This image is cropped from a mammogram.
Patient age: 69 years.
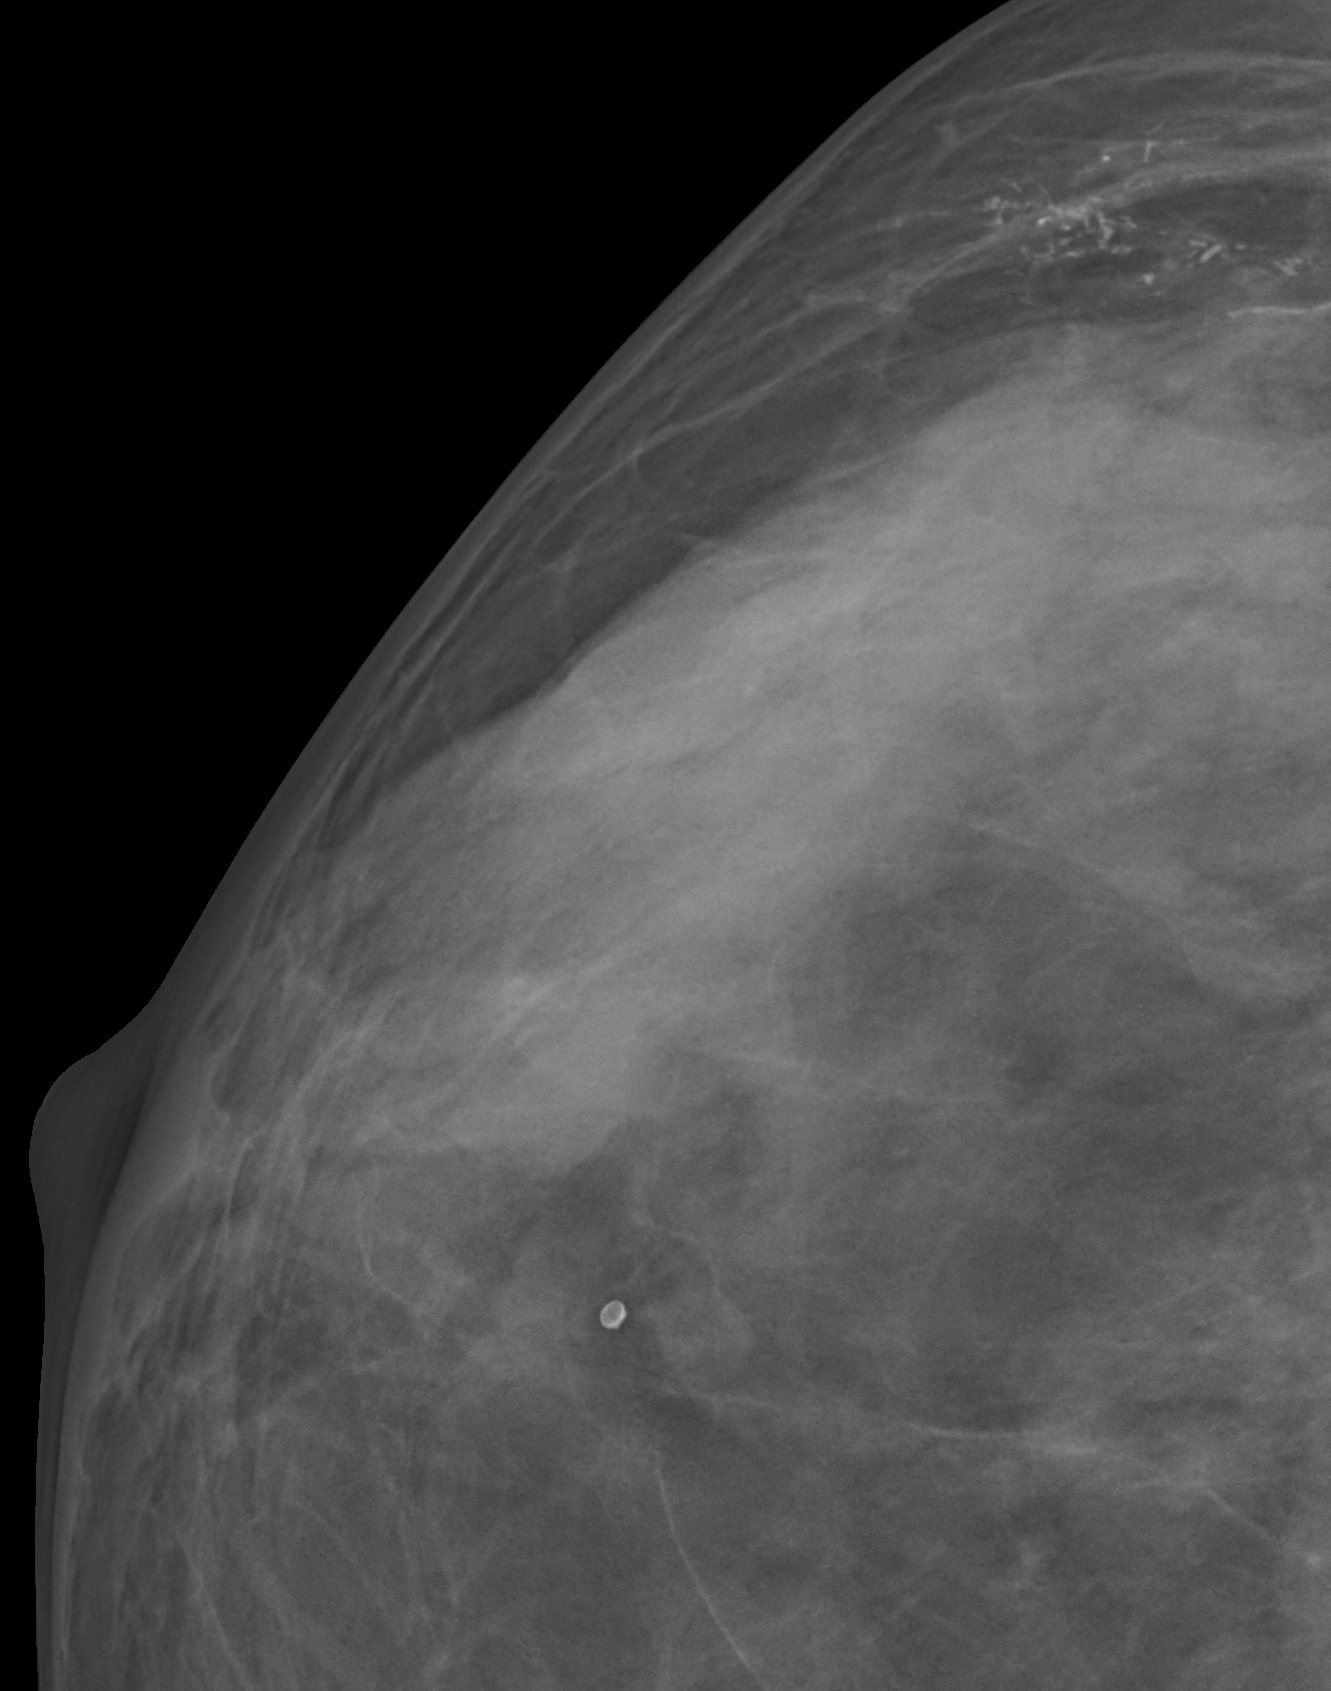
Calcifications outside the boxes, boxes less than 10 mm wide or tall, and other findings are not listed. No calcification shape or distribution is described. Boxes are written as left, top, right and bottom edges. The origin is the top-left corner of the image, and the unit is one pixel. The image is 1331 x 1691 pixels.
In the image, one box marks calcifications, at {"left": 925, "top": 137, "right": 1321, "bottom": 387}.